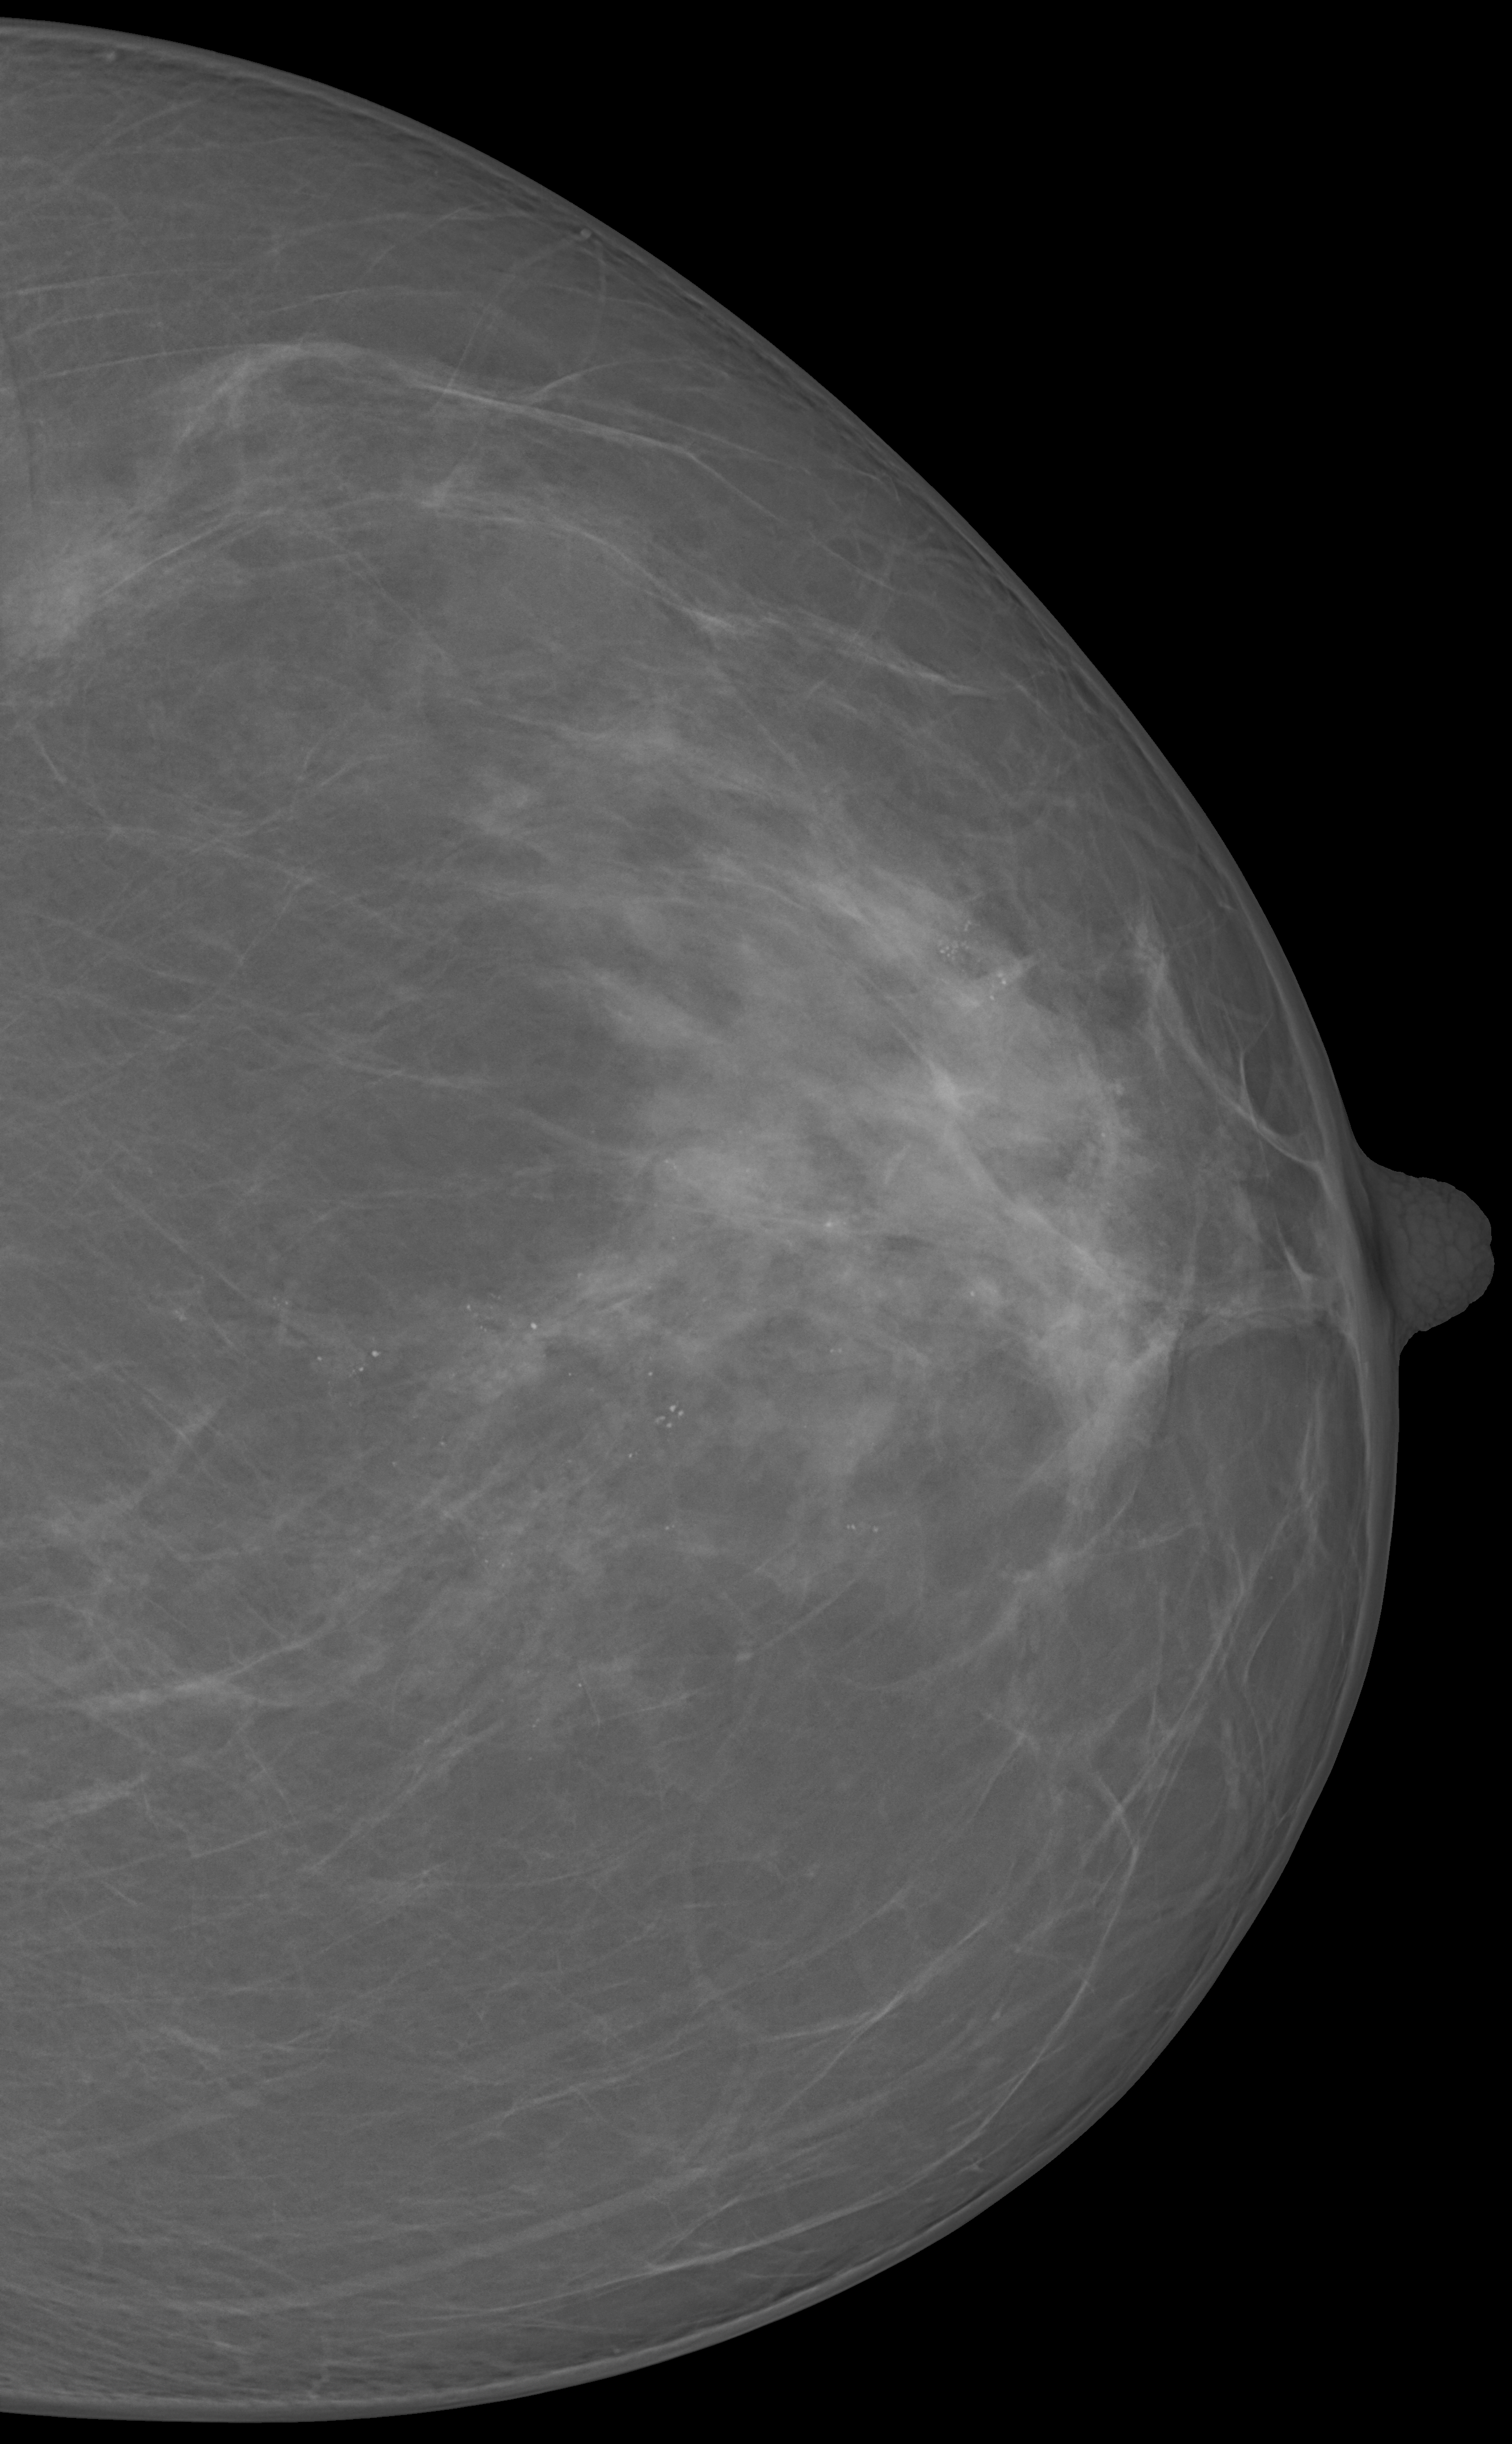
Mammogram of the left breast, craniocaudal (CC) view.
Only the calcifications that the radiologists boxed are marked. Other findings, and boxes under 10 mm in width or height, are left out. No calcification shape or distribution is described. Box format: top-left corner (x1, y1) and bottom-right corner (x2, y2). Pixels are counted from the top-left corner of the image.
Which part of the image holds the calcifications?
In the image, one box marks microcalcifications, at (x1=249, y1=908, x2=1024, y2=1783).